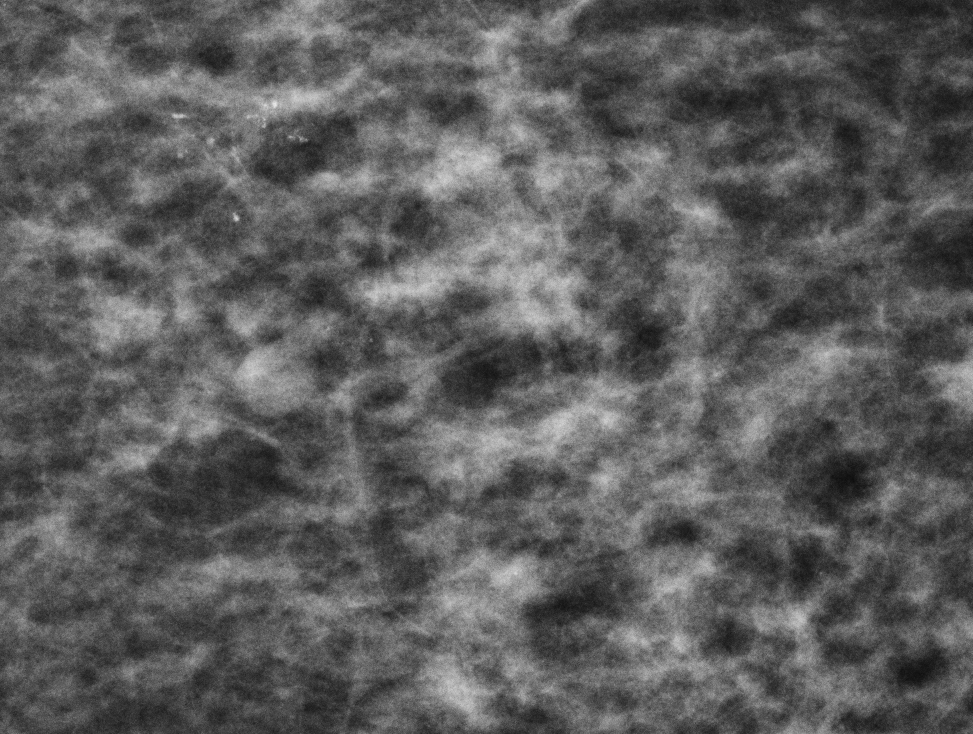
Cropped detail of a digital mammogram.
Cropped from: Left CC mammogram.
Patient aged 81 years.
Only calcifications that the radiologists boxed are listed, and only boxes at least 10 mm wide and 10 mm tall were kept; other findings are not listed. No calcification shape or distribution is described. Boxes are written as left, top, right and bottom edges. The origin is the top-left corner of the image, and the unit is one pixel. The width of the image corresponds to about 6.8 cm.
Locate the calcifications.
Microcalcifications are marked (one box): {"left": 148, "top": 69, "right": 344, "bottom": 217}.
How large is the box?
The box measures about 14 x 10 mm (width x height).